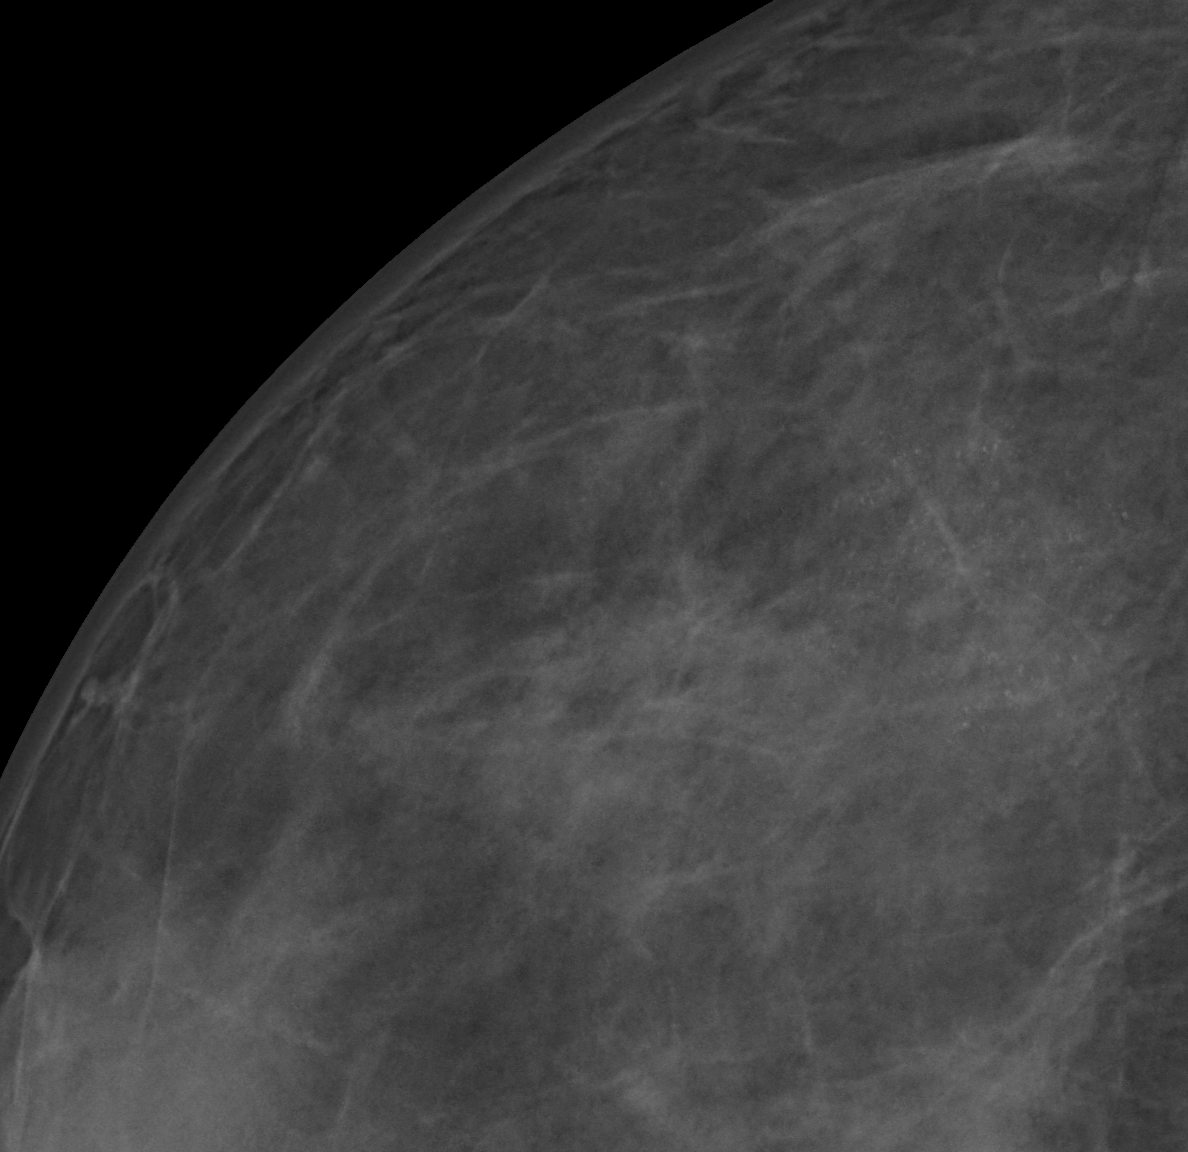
Part of a mammogram, cropped from the full view.
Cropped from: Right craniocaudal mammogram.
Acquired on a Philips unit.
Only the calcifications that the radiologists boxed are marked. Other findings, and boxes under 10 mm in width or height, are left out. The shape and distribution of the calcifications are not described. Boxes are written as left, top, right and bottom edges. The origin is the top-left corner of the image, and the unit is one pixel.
{"finding": "microcalcifications", "boxes": [{"left": 864, "top": 434, "right": 1147, "bottom": 751}]}